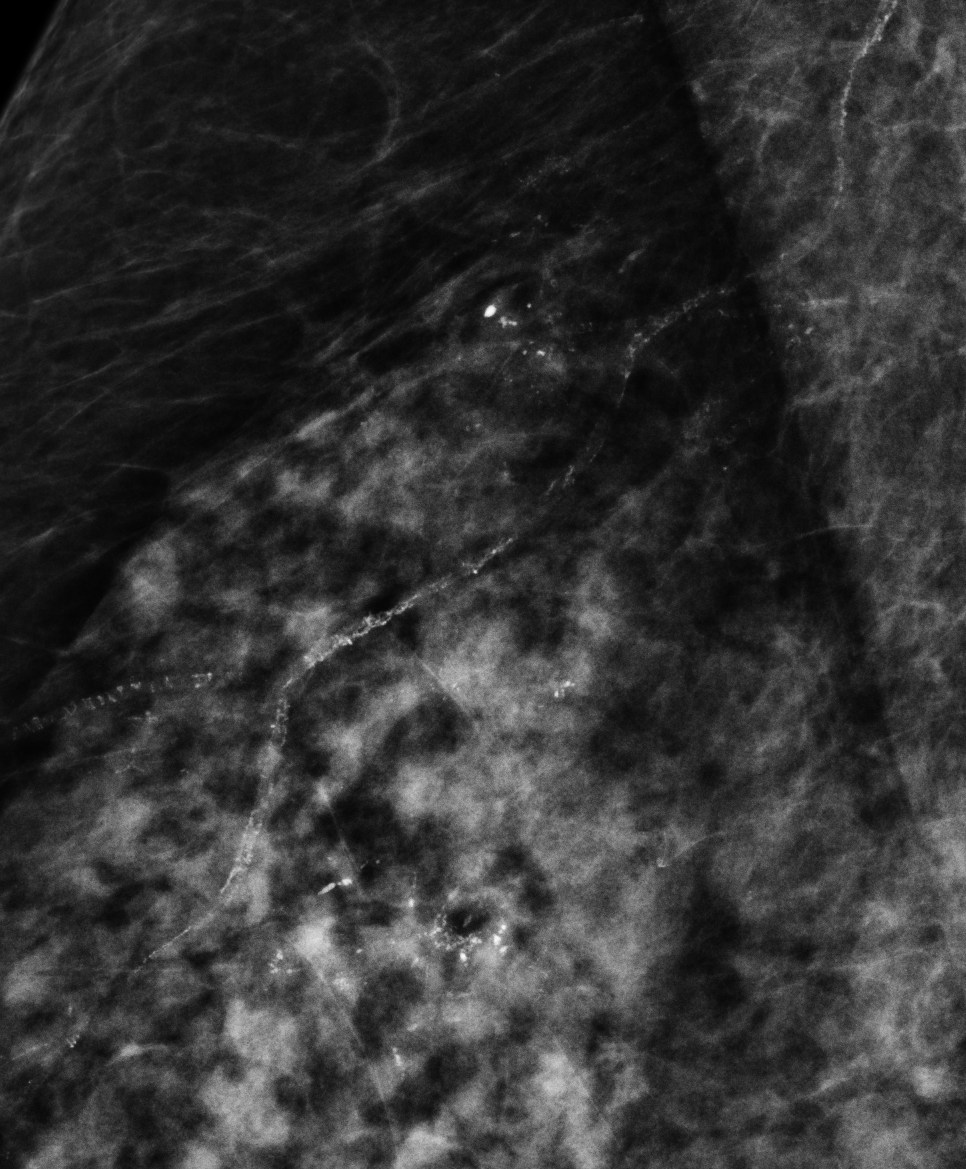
Close-up crop from a mammogram.
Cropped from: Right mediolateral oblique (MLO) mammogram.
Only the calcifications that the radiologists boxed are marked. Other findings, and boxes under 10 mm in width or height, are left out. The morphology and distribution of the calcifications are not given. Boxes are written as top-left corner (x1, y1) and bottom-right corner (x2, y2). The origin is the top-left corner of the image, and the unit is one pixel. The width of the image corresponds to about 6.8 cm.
In the image, two boxes mark microcalcifications, at (x1=238, y1=855, x2=579, y2=1069) and (x1=417, y1=238, x2=654, y2=446).
The boxes measure about 24 x 15 mm and 17 x 15 mm (width x height).